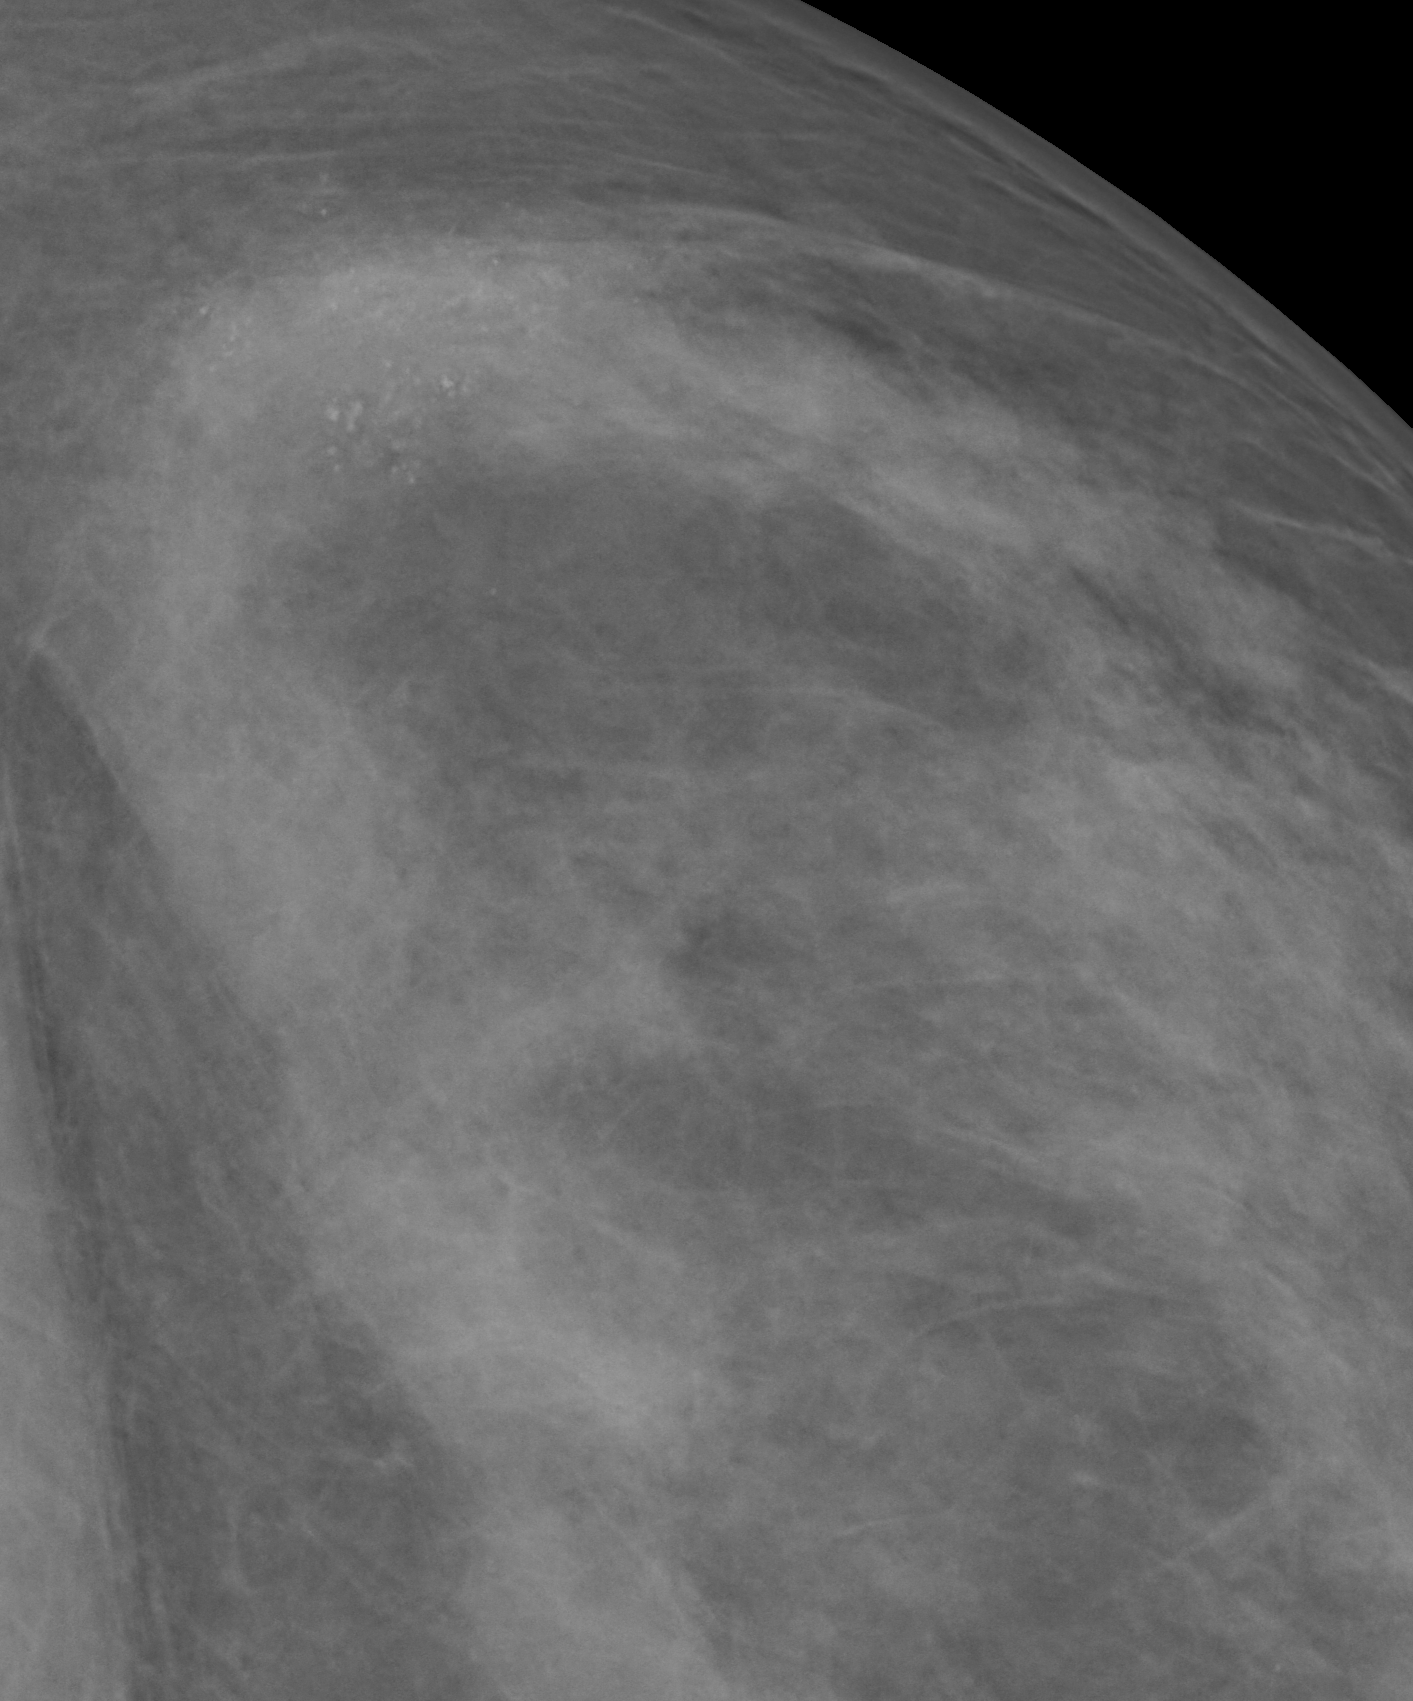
This image is cropped from a mammogram.
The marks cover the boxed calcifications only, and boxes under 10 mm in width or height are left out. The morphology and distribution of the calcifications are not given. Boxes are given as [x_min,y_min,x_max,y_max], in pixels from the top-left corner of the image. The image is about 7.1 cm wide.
The radiologists marked microcalcifications: [156,231,628,490].
Size of the box: about 24 x 13 mm (width x height).